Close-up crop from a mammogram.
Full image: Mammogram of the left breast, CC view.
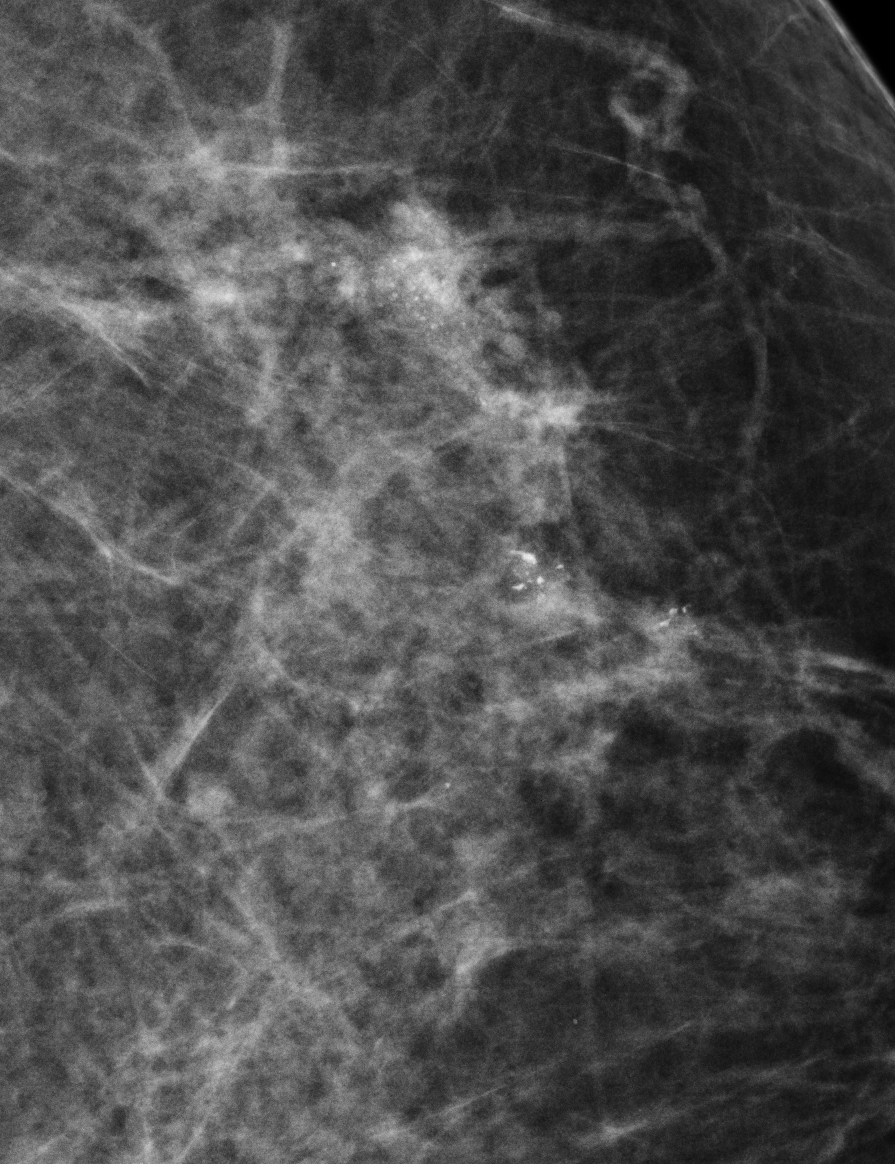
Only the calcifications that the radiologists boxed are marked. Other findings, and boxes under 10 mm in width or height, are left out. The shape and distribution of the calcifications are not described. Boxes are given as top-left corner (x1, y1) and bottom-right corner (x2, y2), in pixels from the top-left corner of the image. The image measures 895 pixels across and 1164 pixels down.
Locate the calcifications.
In the image, two boxes mark calcifications, at (x1=264, y1=184, x2=509, y2=372) and (x1=460, y1=484, x2=744, y2=726).